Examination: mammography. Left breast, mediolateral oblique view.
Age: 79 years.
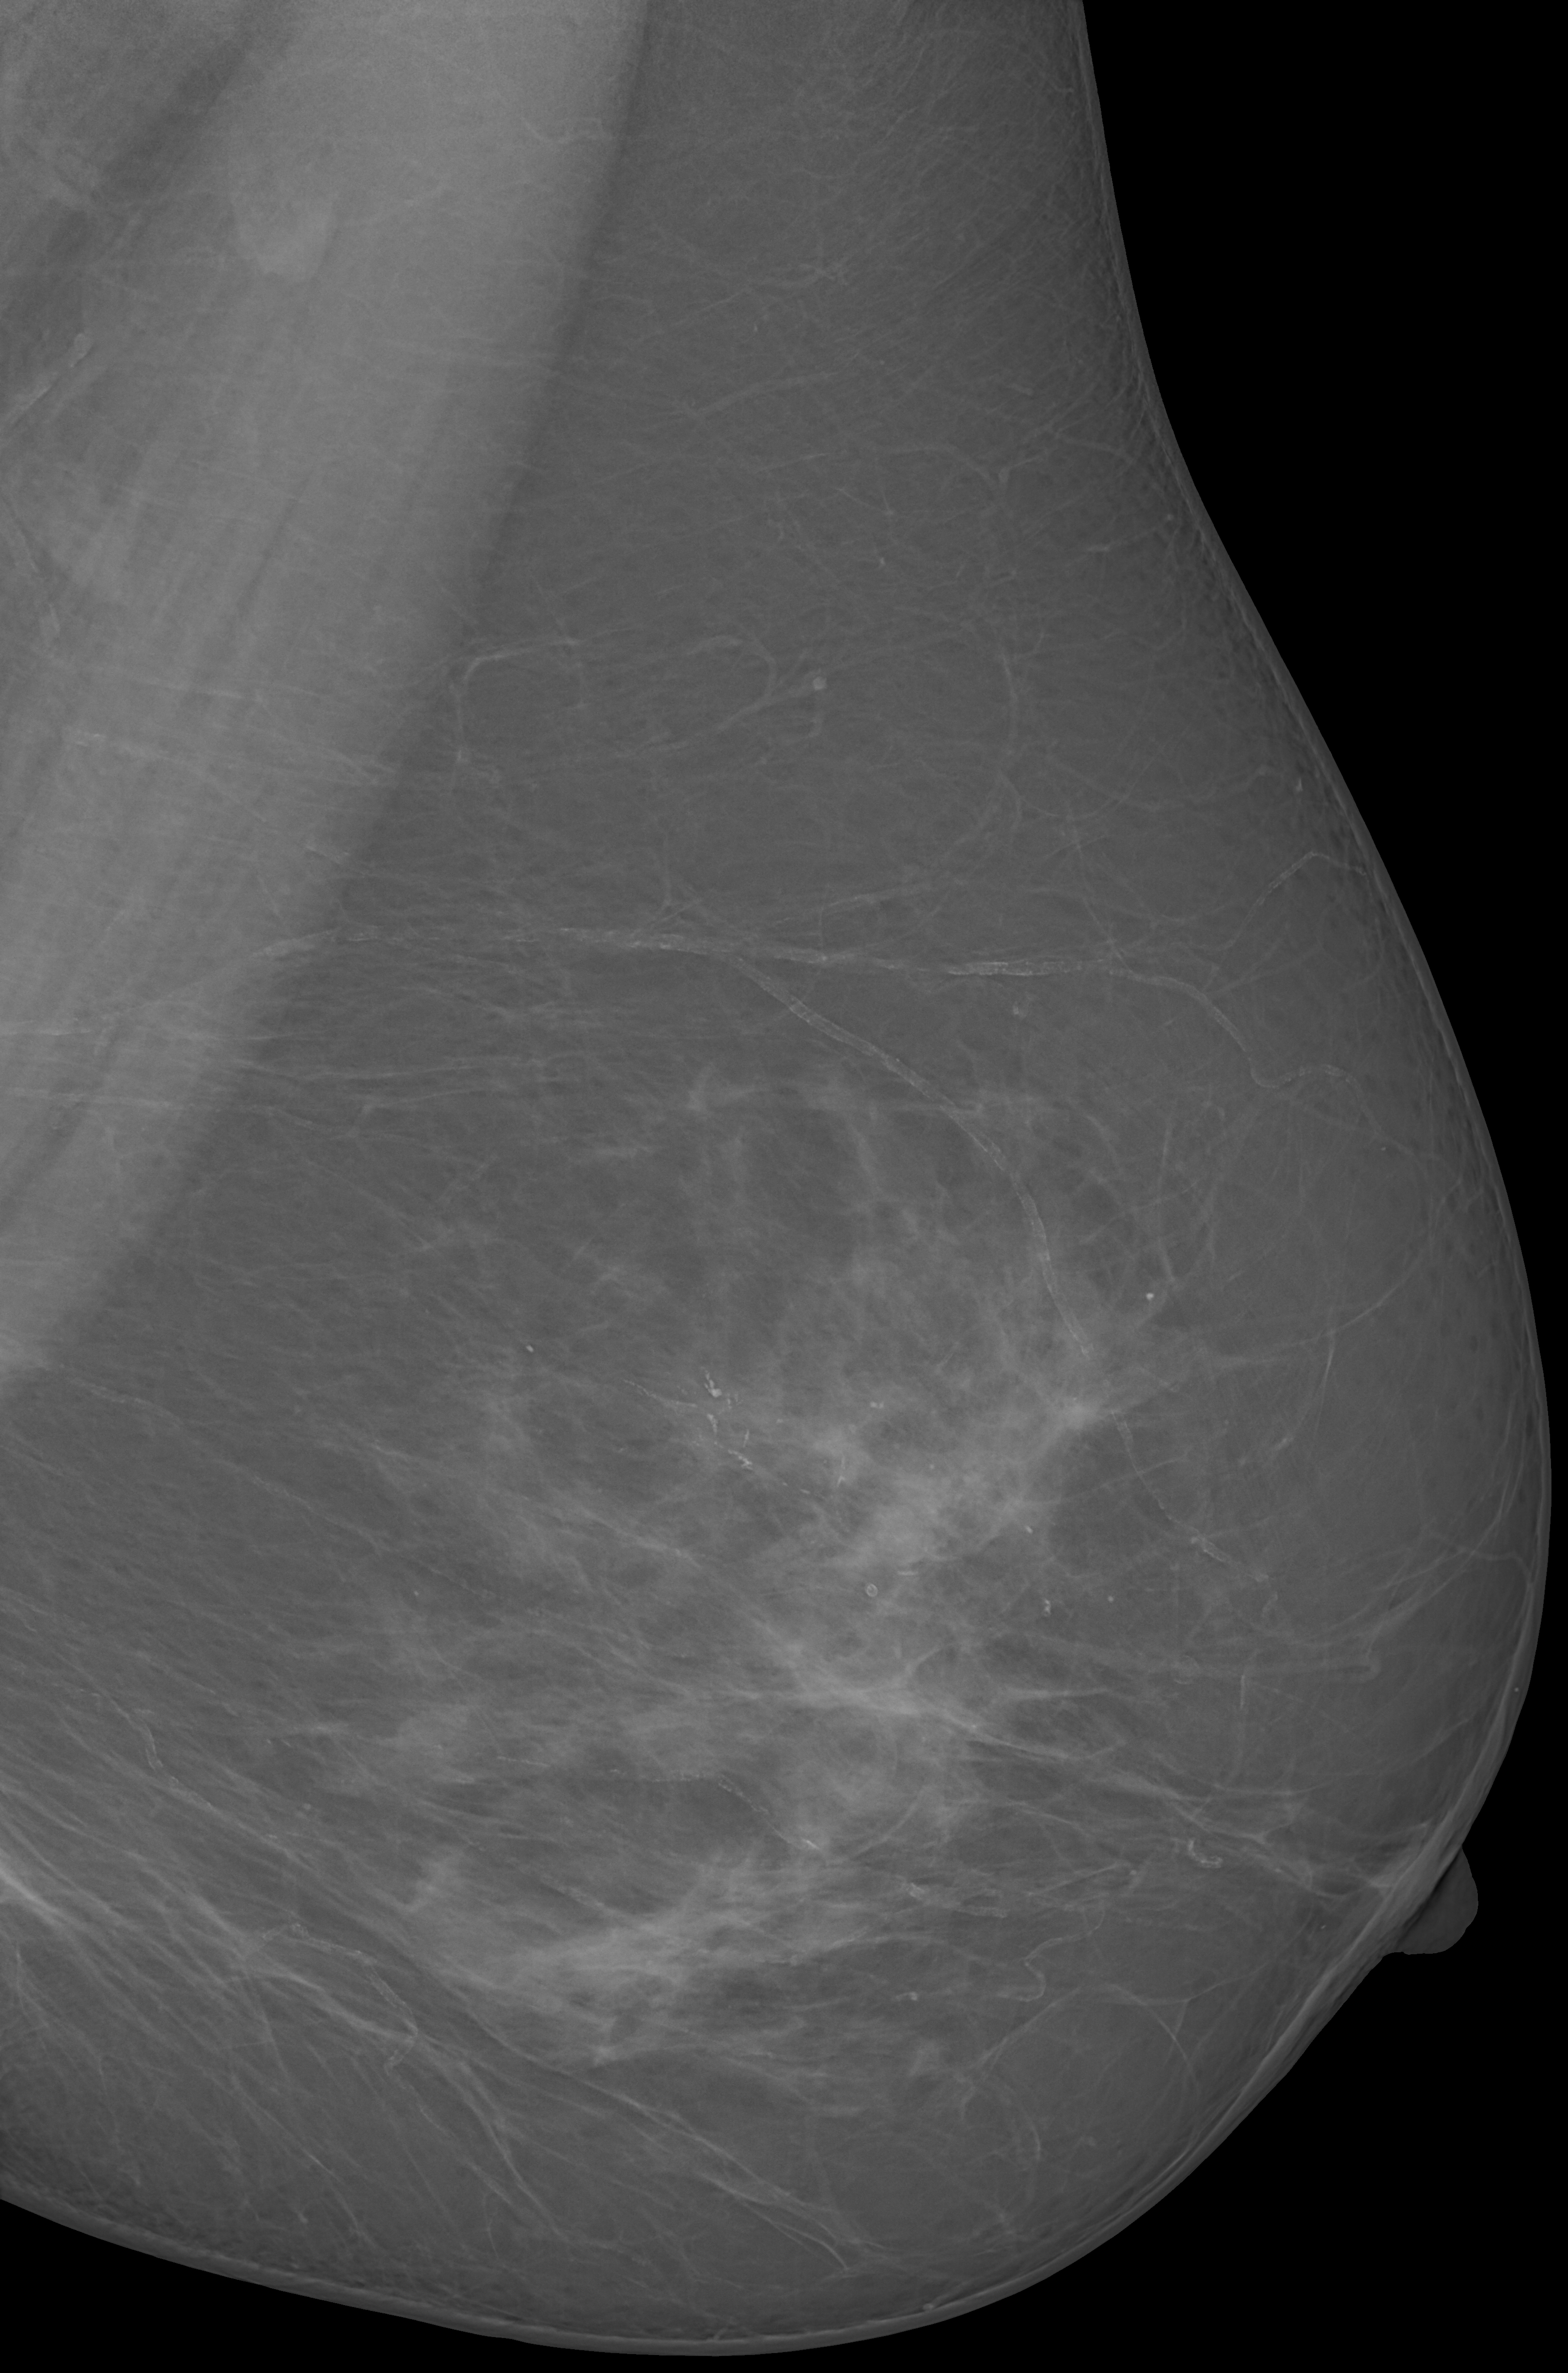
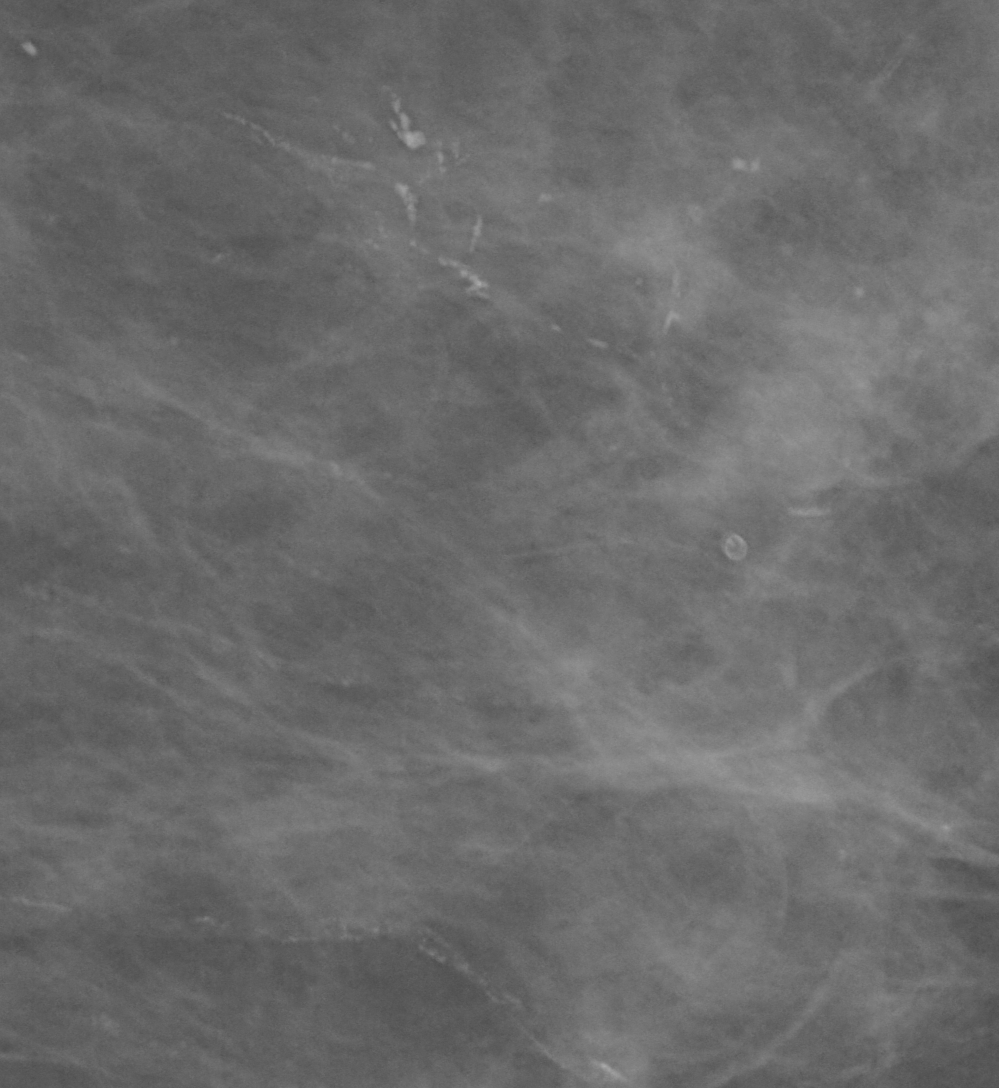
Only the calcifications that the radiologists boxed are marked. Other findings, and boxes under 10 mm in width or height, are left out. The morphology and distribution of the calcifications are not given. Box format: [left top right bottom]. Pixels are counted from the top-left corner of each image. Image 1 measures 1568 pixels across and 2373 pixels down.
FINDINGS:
Marked in image 1: calcifications, at [625 1363 880 1516].
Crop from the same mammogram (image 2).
In image 2, the box around the marked calcifications lies at [225 79 753 394].